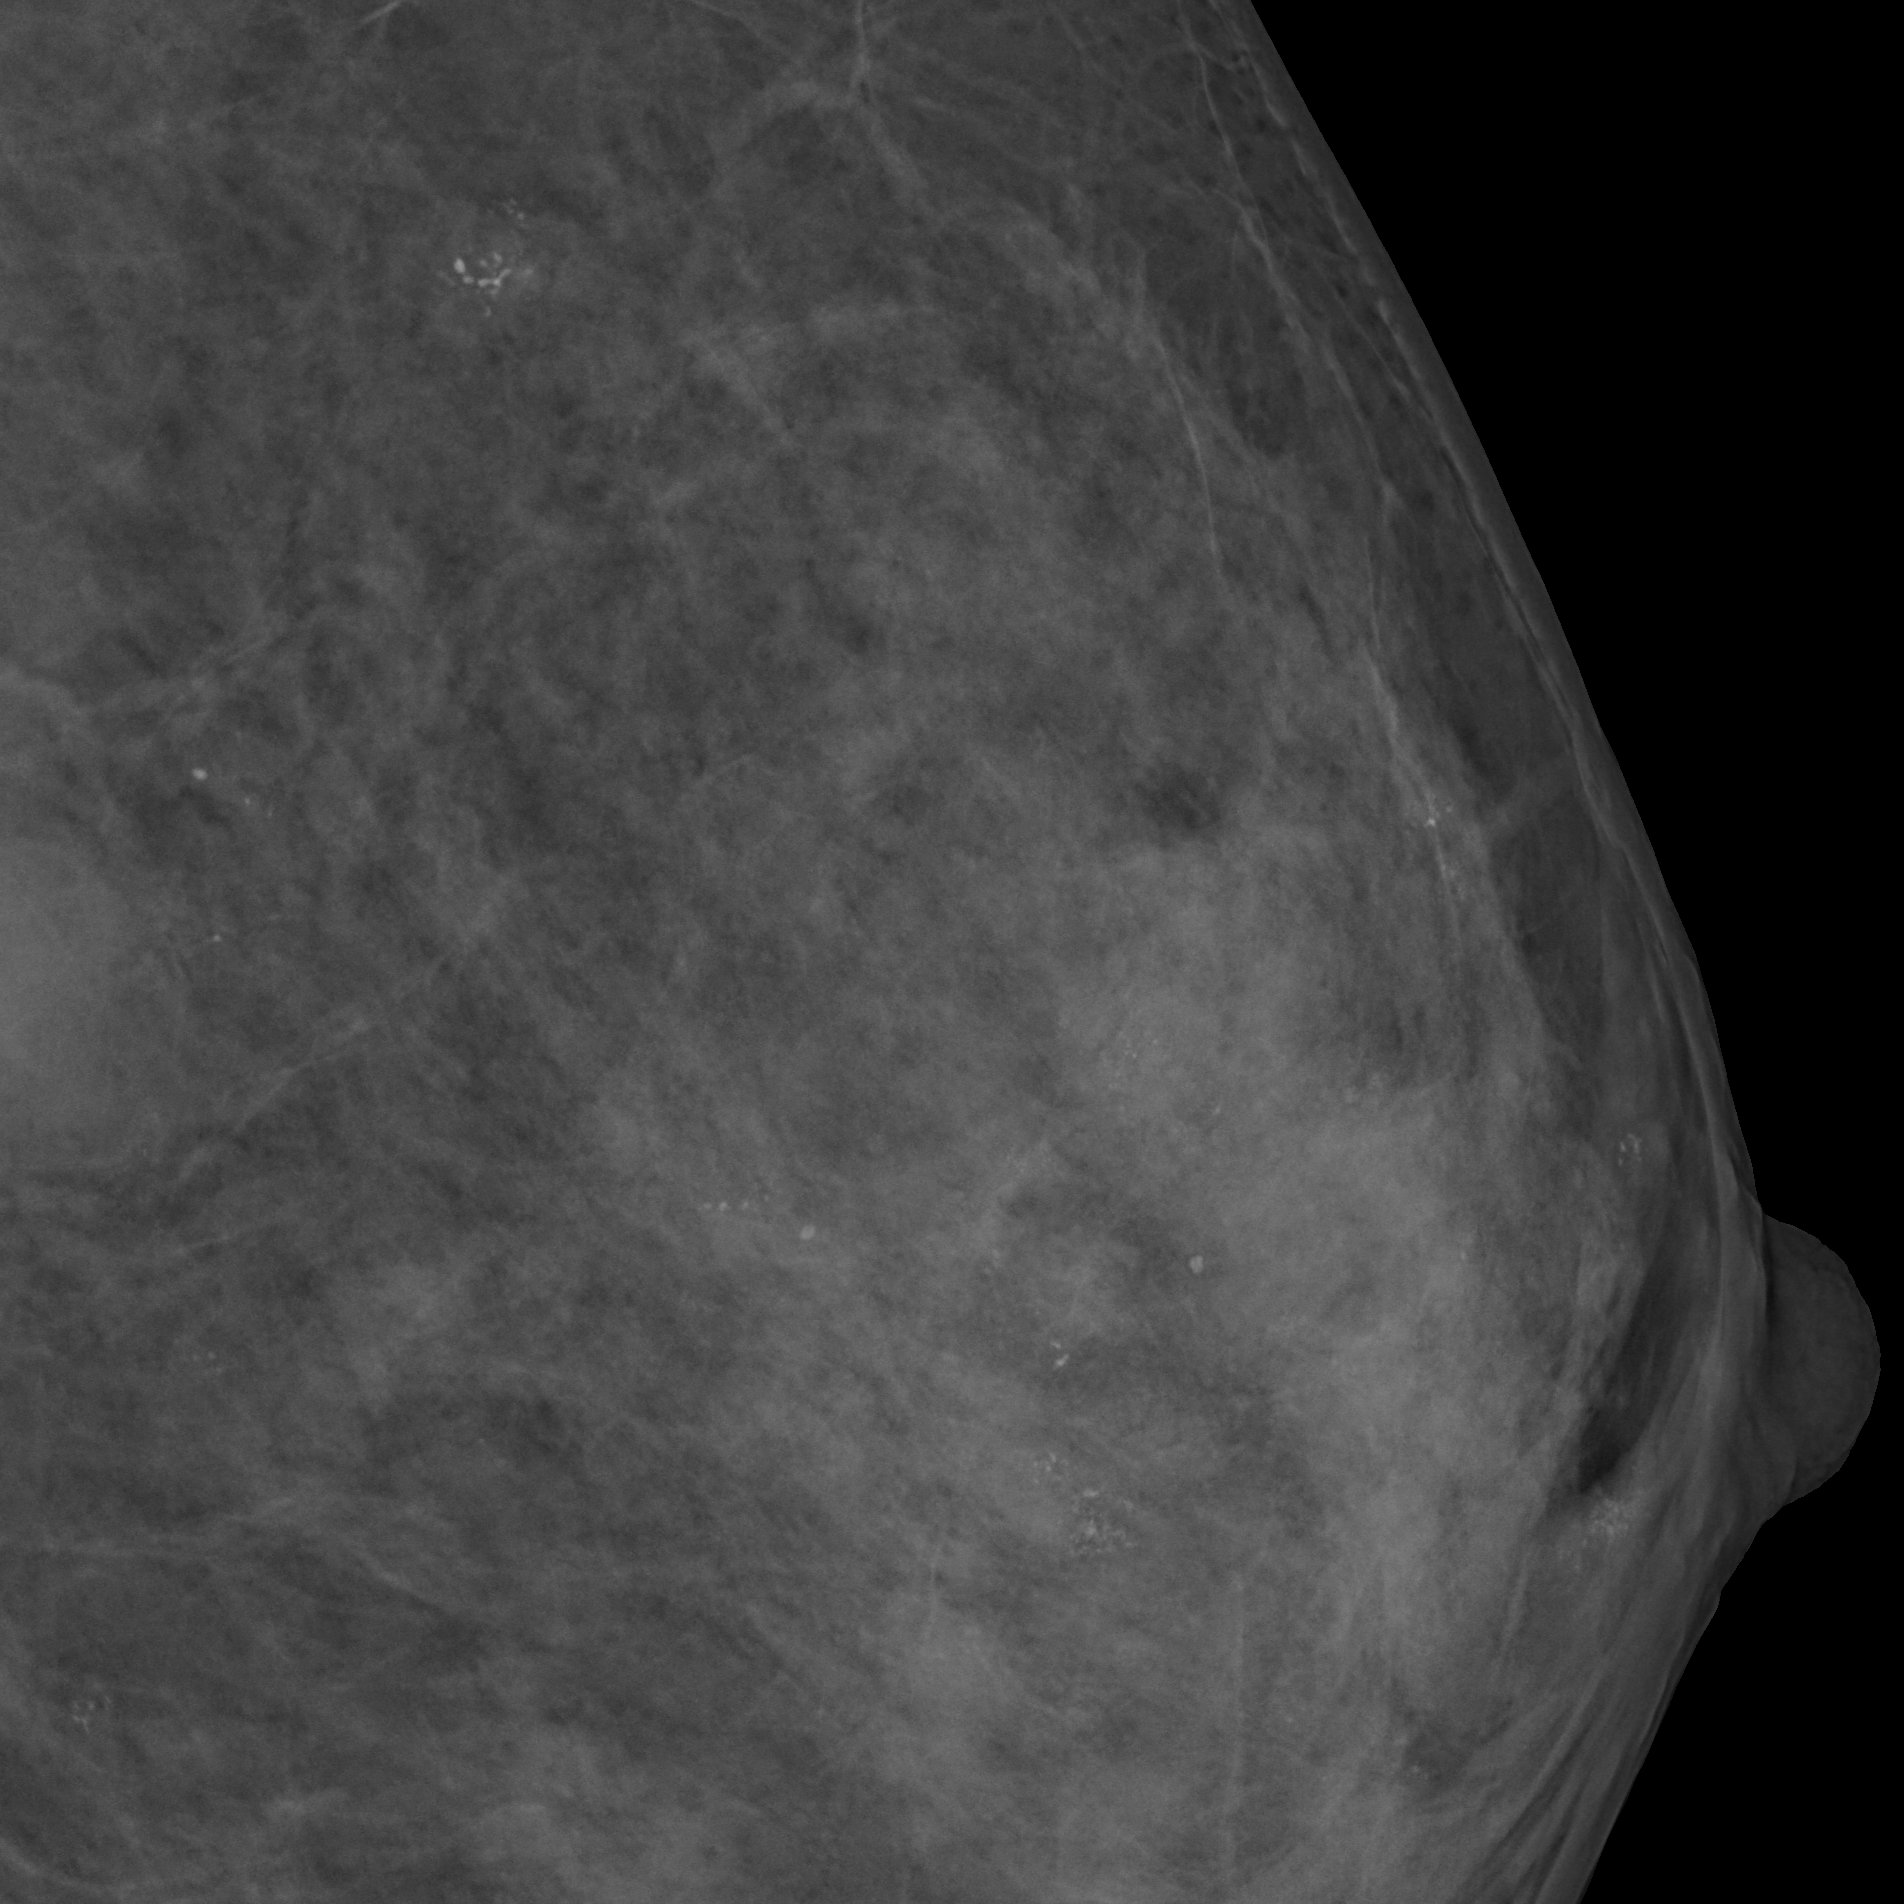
Part of a mammogram, cropped from the full view.
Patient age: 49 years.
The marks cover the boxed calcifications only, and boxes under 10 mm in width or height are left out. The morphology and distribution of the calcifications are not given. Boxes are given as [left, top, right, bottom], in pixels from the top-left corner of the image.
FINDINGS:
The radiologists marked microcalcifications: [586, 781, 1647, 1815].